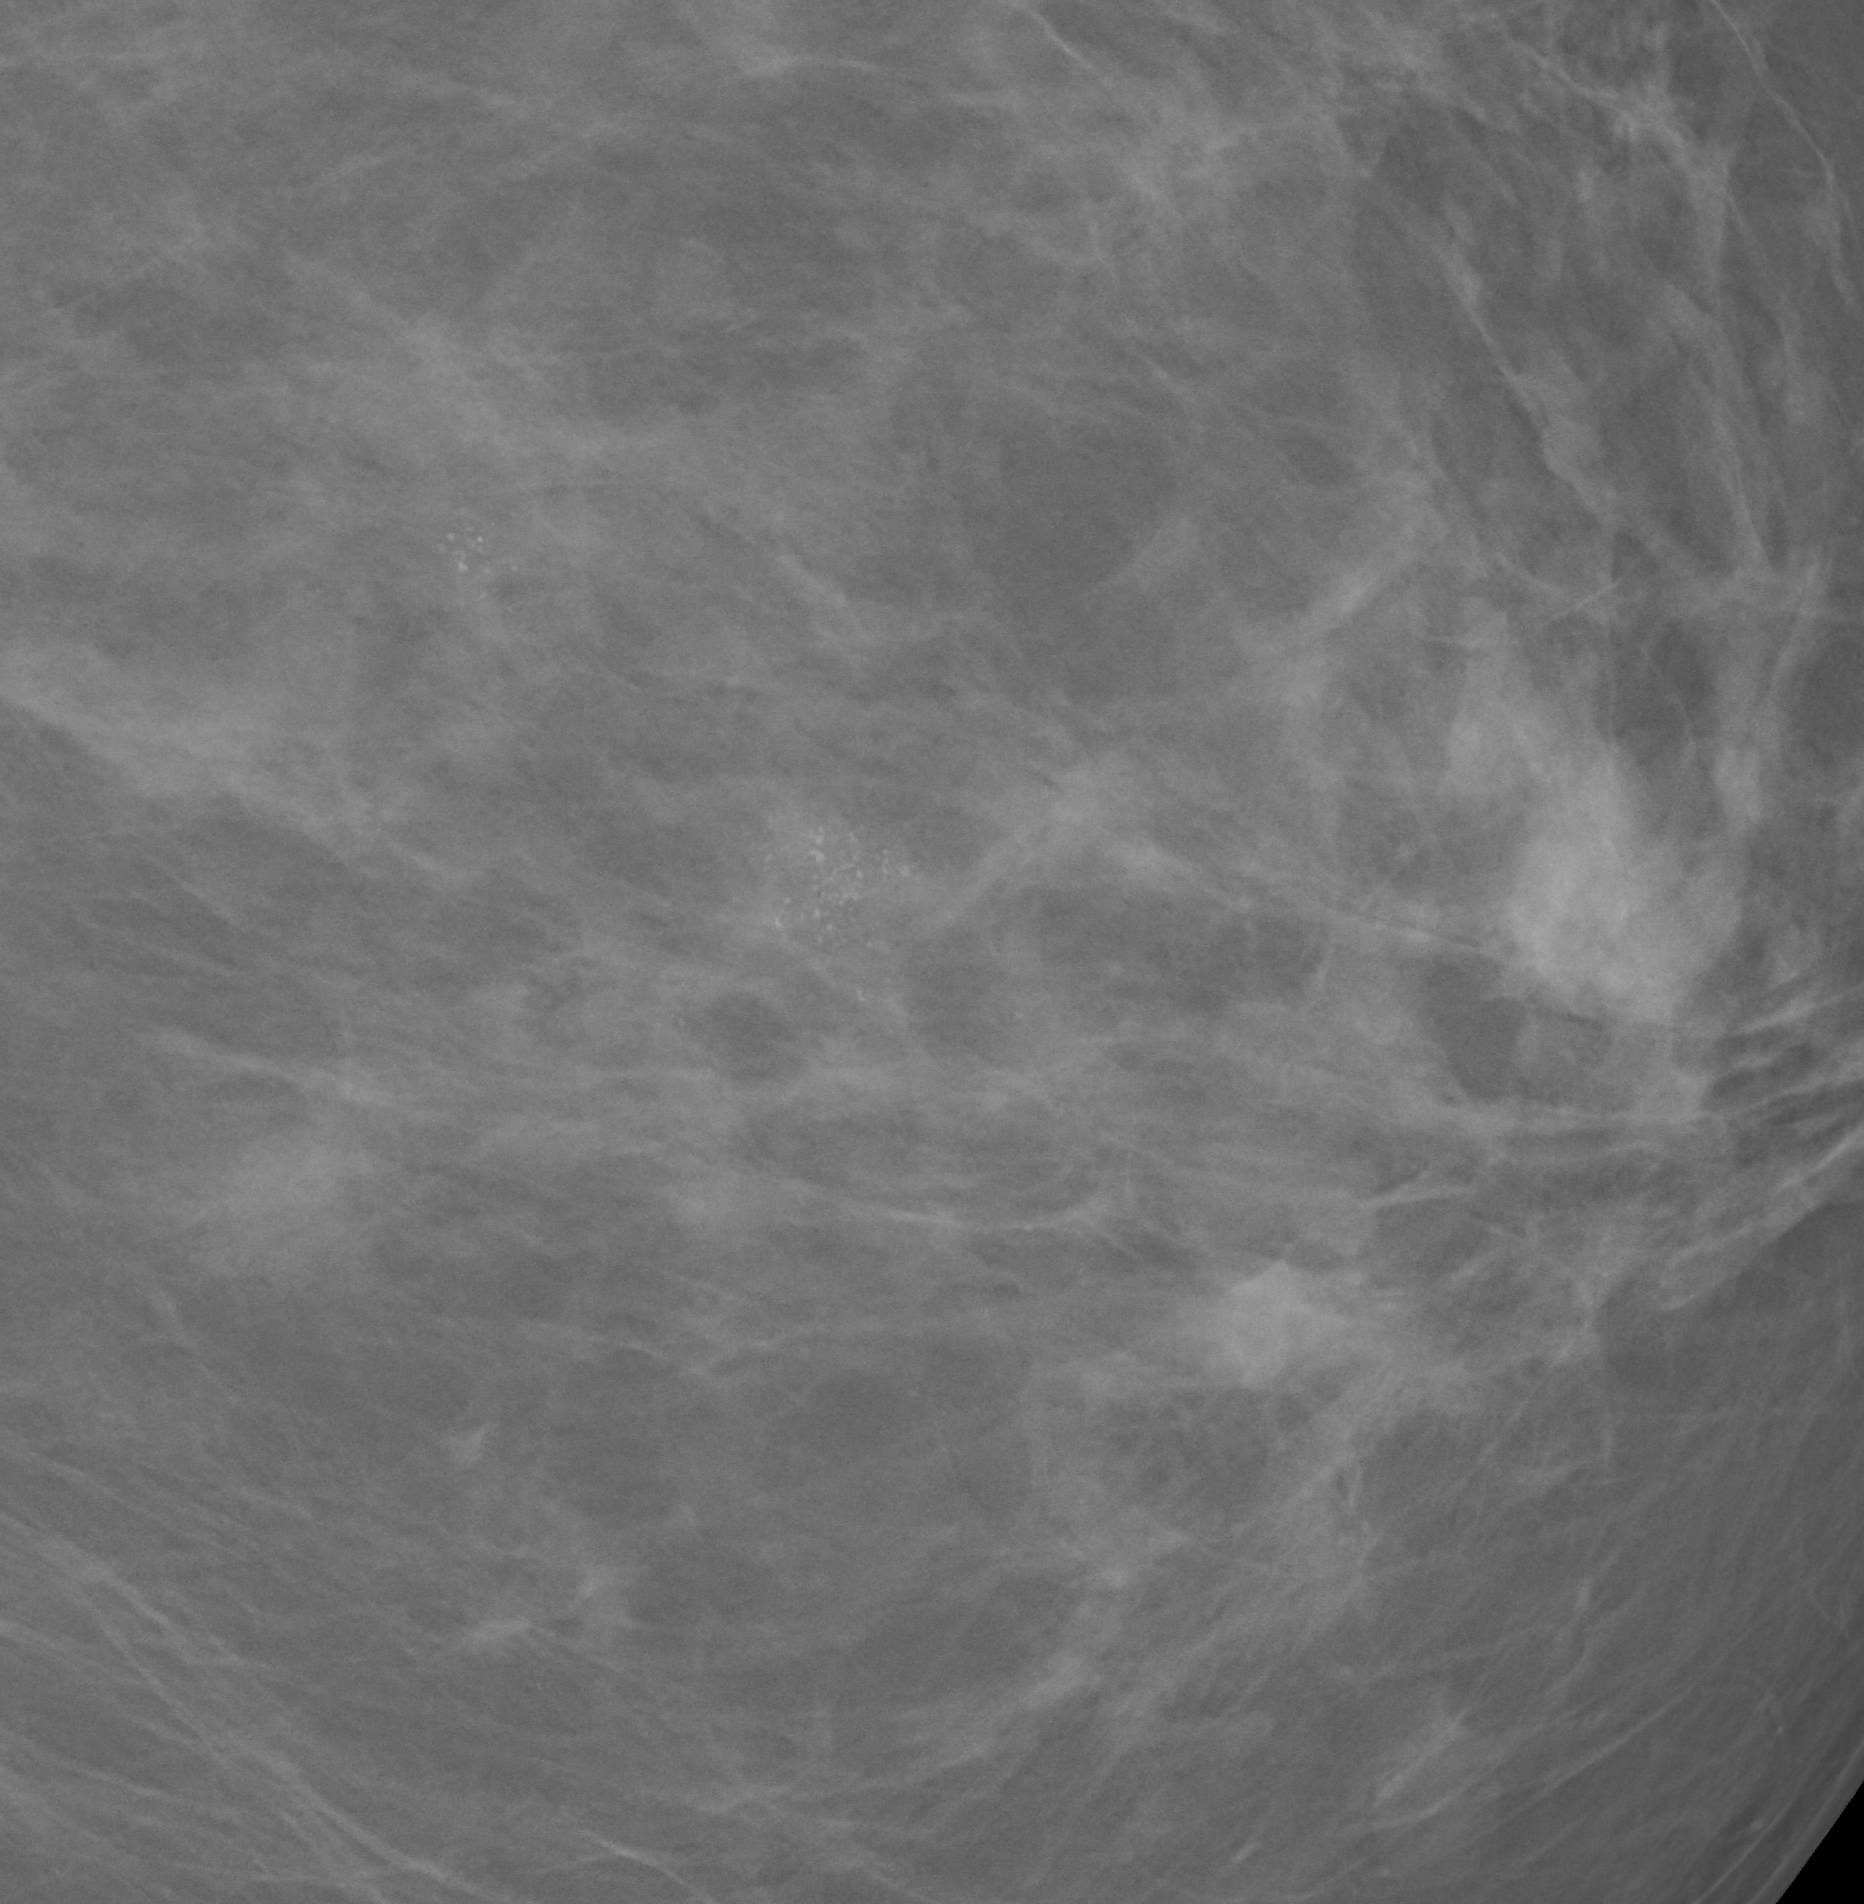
Cropped detail of a digital mammogram.
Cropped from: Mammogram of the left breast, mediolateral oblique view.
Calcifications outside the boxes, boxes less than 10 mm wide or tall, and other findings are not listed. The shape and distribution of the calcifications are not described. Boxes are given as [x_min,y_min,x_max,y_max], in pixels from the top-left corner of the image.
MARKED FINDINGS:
Marked: calcifications, at [386,474,923,999].